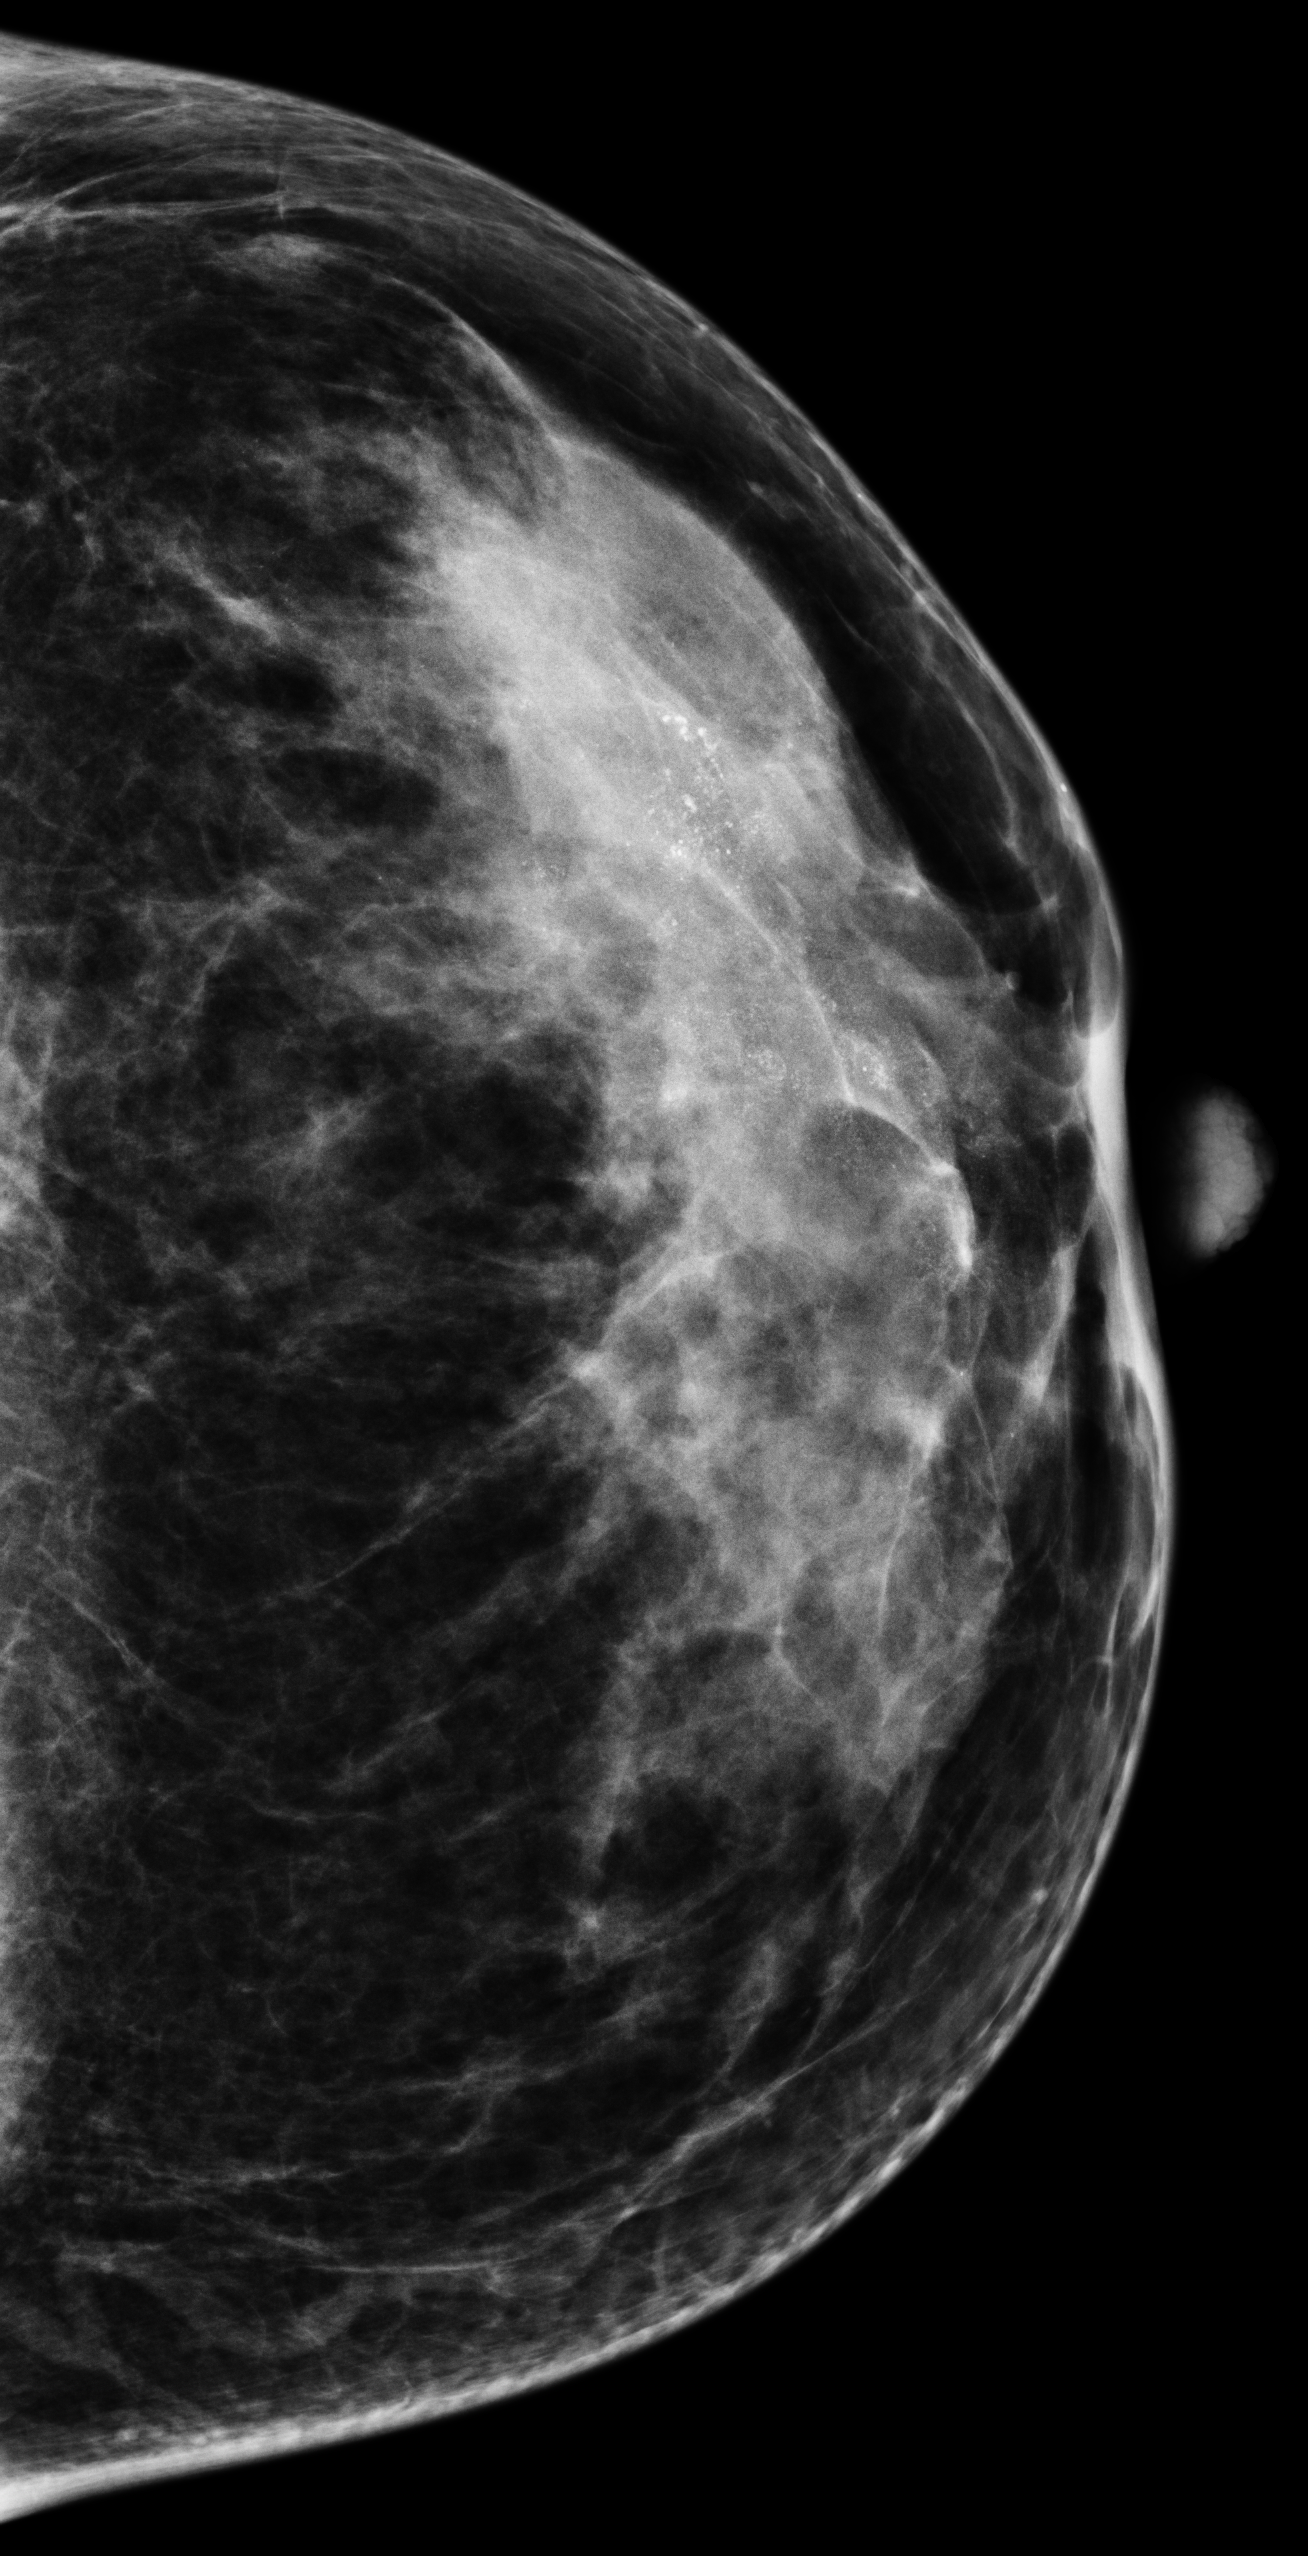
Digital mammography, left breast, craniocaudal projection.
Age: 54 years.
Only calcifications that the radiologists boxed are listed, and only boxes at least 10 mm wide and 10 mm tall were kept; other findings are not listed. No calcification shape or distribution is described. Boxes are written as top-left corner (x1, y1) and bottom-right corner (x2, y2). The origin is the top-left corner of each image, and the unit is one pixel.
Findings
Marked in image 1: microcalcifications, at (x1=530, y1=682, x2=1047, y2=1223).
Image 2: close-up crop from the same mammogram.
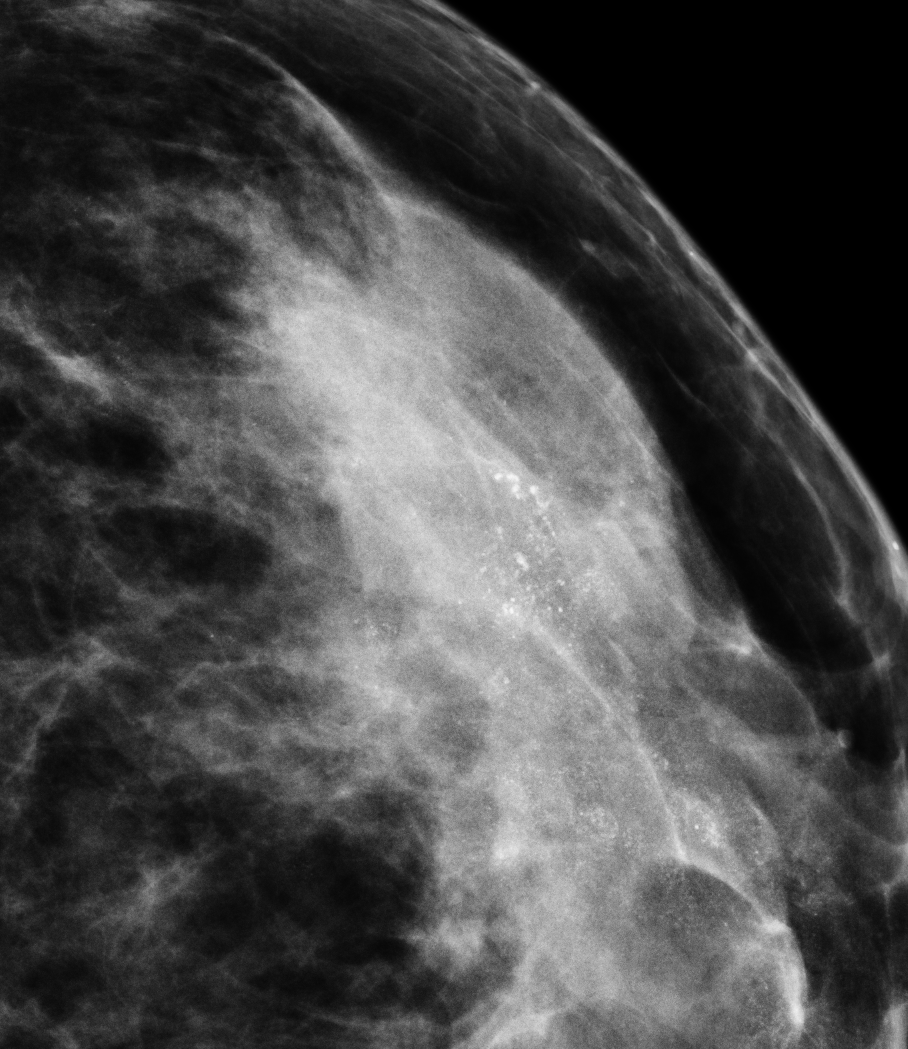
In image 2, one box marks microcalcifications, at (x1=362, y1=440, x2=879, y2=981).